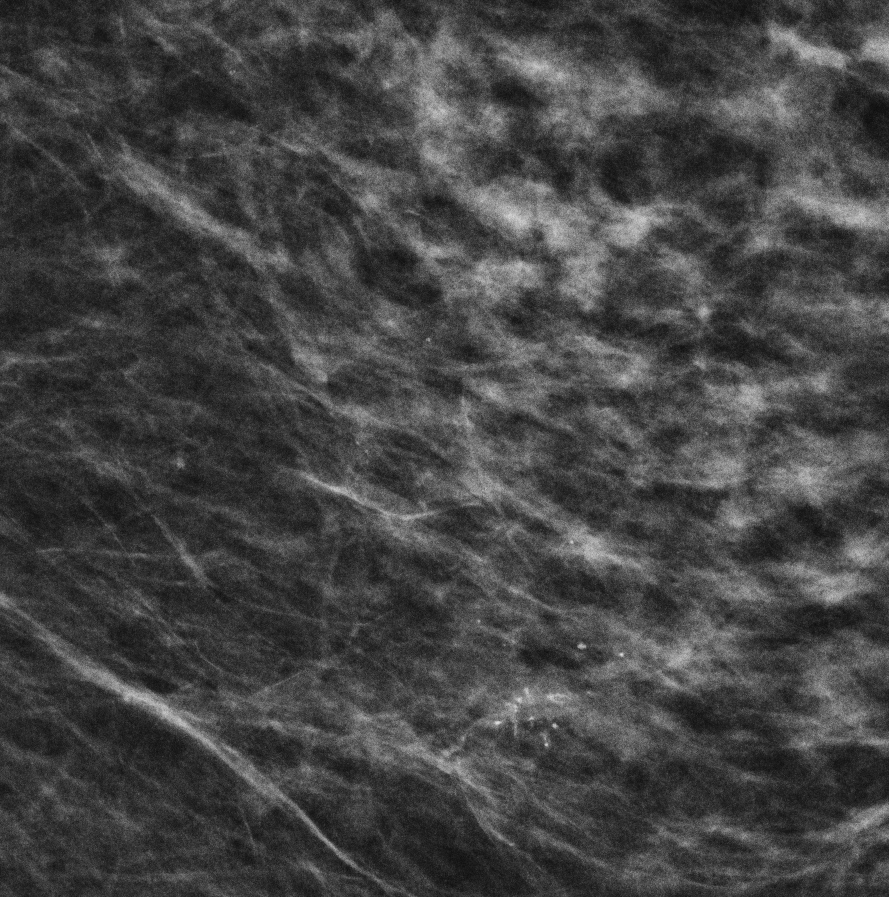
Close-up crop from a mammogram.
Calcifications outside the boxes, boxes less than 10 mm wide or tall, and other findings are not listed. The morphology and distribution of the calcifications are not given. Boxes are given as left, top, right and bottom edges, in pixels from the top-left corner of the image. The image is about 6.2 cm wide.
In the image, one box marks microcalcifications, at {"left": 453, "top": 635, "right": 643, "bottom": 781}.
Size of the box: about 13 x 10 mm (width x height).